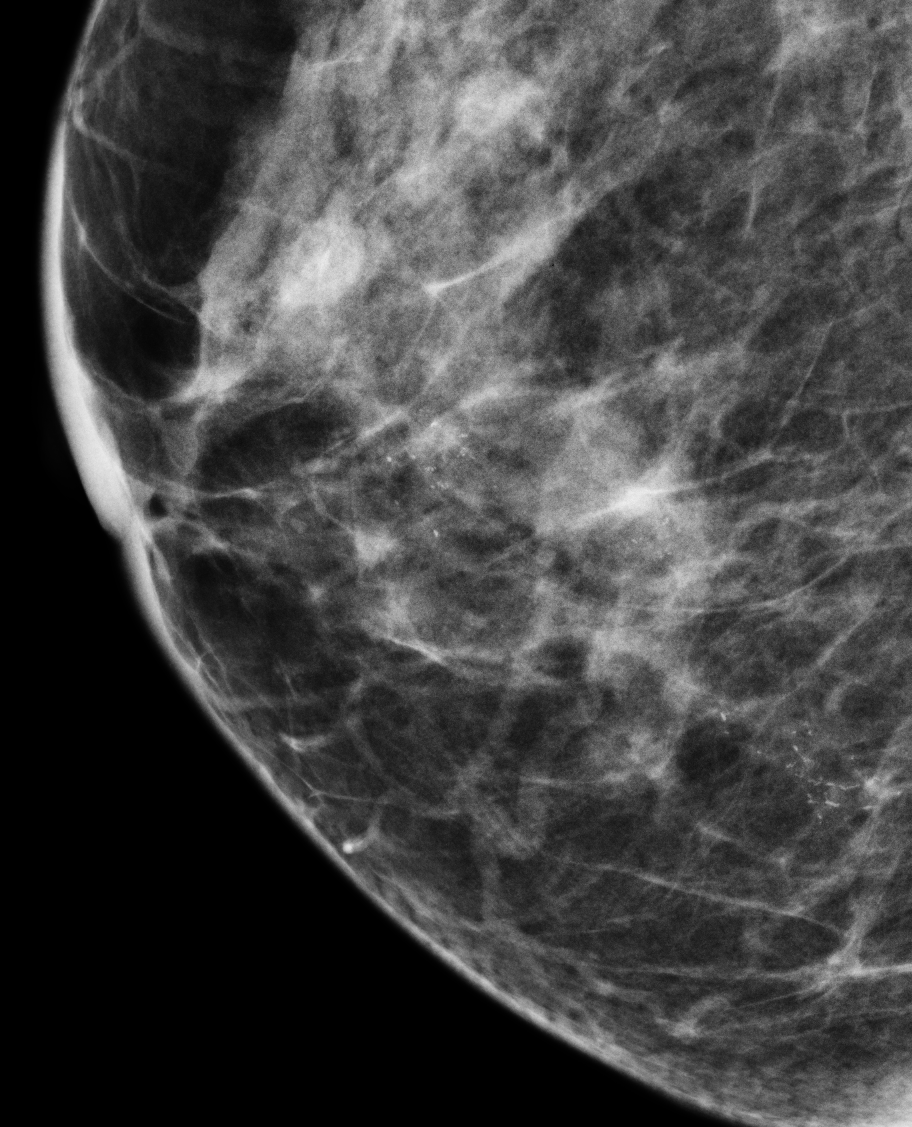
Close-up crop from a mammogram.
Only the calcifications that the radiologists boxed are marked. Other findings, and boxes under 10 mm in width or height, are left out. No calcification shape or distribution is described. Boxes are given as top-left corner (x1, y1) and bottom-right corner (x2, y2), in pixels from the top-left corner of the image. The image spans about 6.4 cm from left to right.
Marked calcifications: (x1=357, y1=376, x2=704, y2=568); (x1=704, y1=681, x2=905, y2=836)
Box sizes (width x height): about 24 x 13 mm; 14 x 11 mm